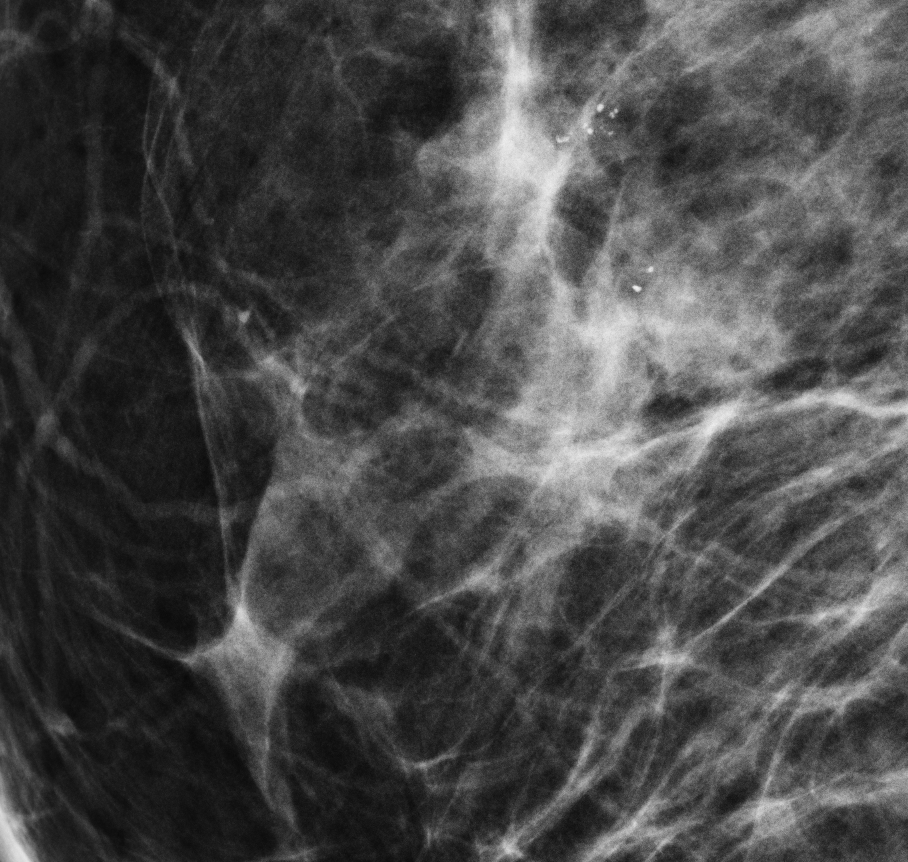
This image is cropped from a mammogram.
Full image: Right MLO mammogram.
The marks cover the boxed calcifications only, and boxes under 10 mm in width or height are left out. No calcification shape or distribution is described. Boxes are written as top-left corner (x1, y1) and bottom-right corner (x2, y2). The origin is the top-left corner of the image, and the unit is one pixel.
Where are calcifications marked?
Marked: calcifications, at {"x1": 514, "y1": 64, "x2": 688, "y2": 336}.